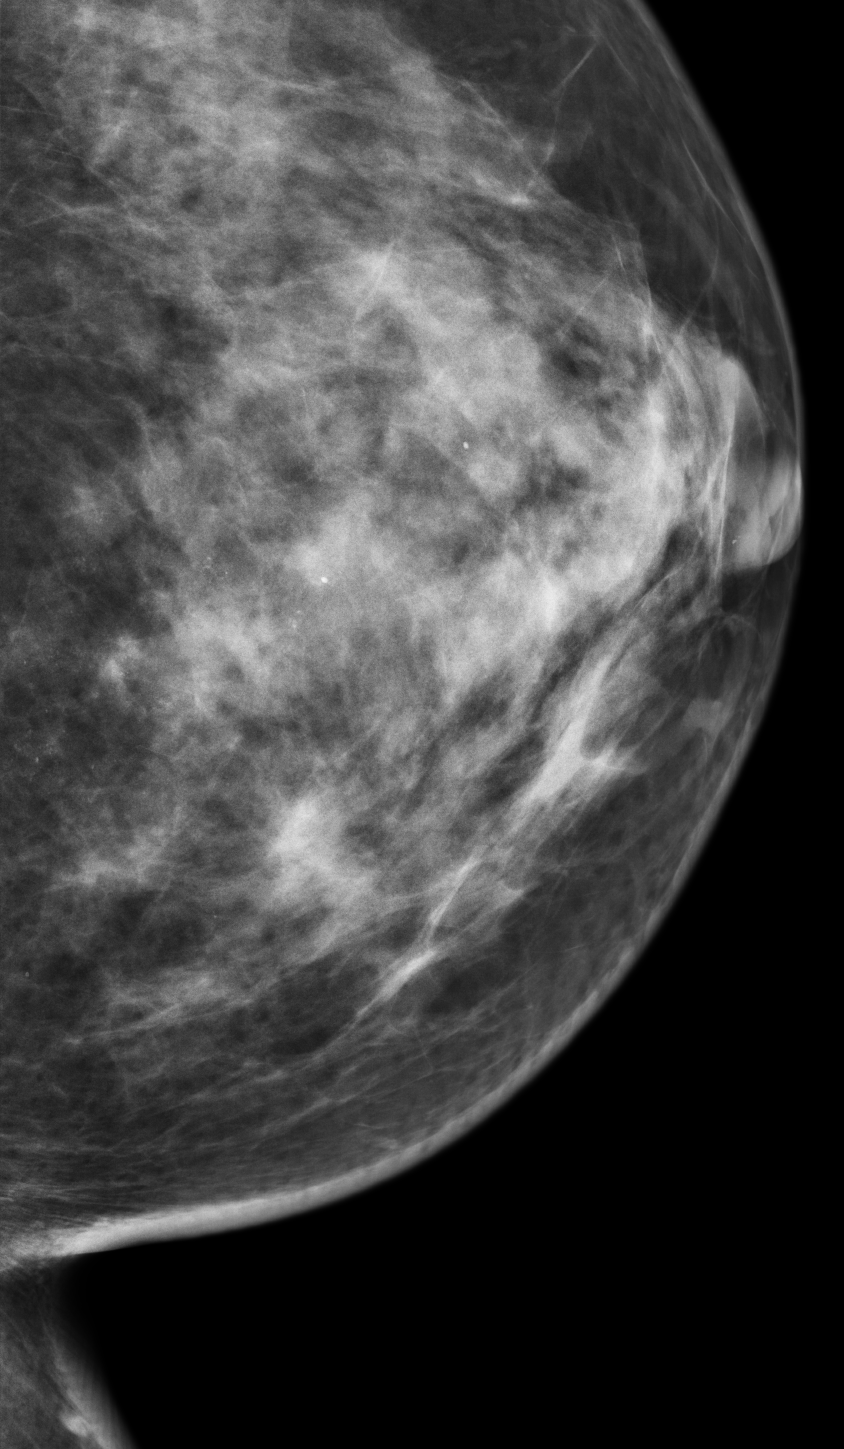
Cropped detail of a digital mammogram.
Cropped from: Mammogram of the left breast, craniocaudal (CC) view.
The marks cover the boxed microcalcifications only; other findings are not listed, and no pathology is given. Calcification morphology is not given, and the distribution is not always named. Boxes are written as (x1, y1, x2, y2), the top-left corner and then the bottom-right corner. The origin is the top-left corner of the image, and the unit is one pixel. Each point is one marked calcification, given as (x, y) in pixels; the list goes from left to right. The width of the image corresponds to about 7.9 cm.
Marked: microcalcifications, at (2, 524, 350, 997).
The box measures about 33 x 45 mm (width x height).
The radiologists marked 20 calcifications individually, at (19, 749), (25, 662), (27, 974), (29, 732), (37, 759), (46, 710), (47, 744), (49, 752), (63, 731), (71, 611), (83, 559), (92, 767), (94, 568), (144, 793), (208, 558), (215, 916), (226, 572), (294, 626), (298, 611), (323, 579).